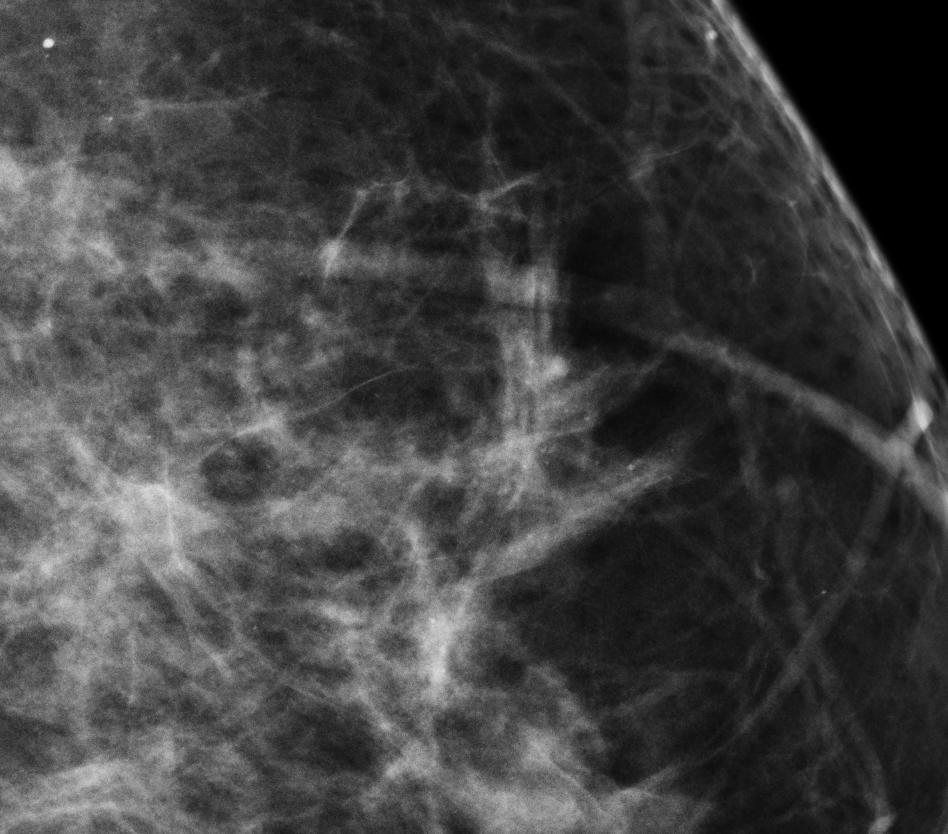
This image is cropped from a mammogram.
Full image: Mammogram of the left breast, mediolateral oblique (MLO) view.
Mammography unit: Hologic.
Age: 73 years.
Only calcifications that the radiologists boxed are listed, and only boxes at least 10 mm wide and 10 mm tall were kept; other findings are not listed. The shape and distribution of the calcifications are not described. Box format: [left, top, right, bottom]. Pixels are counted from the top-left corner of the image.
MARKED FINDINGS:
In the image, one box marks calcifications, at [450, 327, 614, 519].